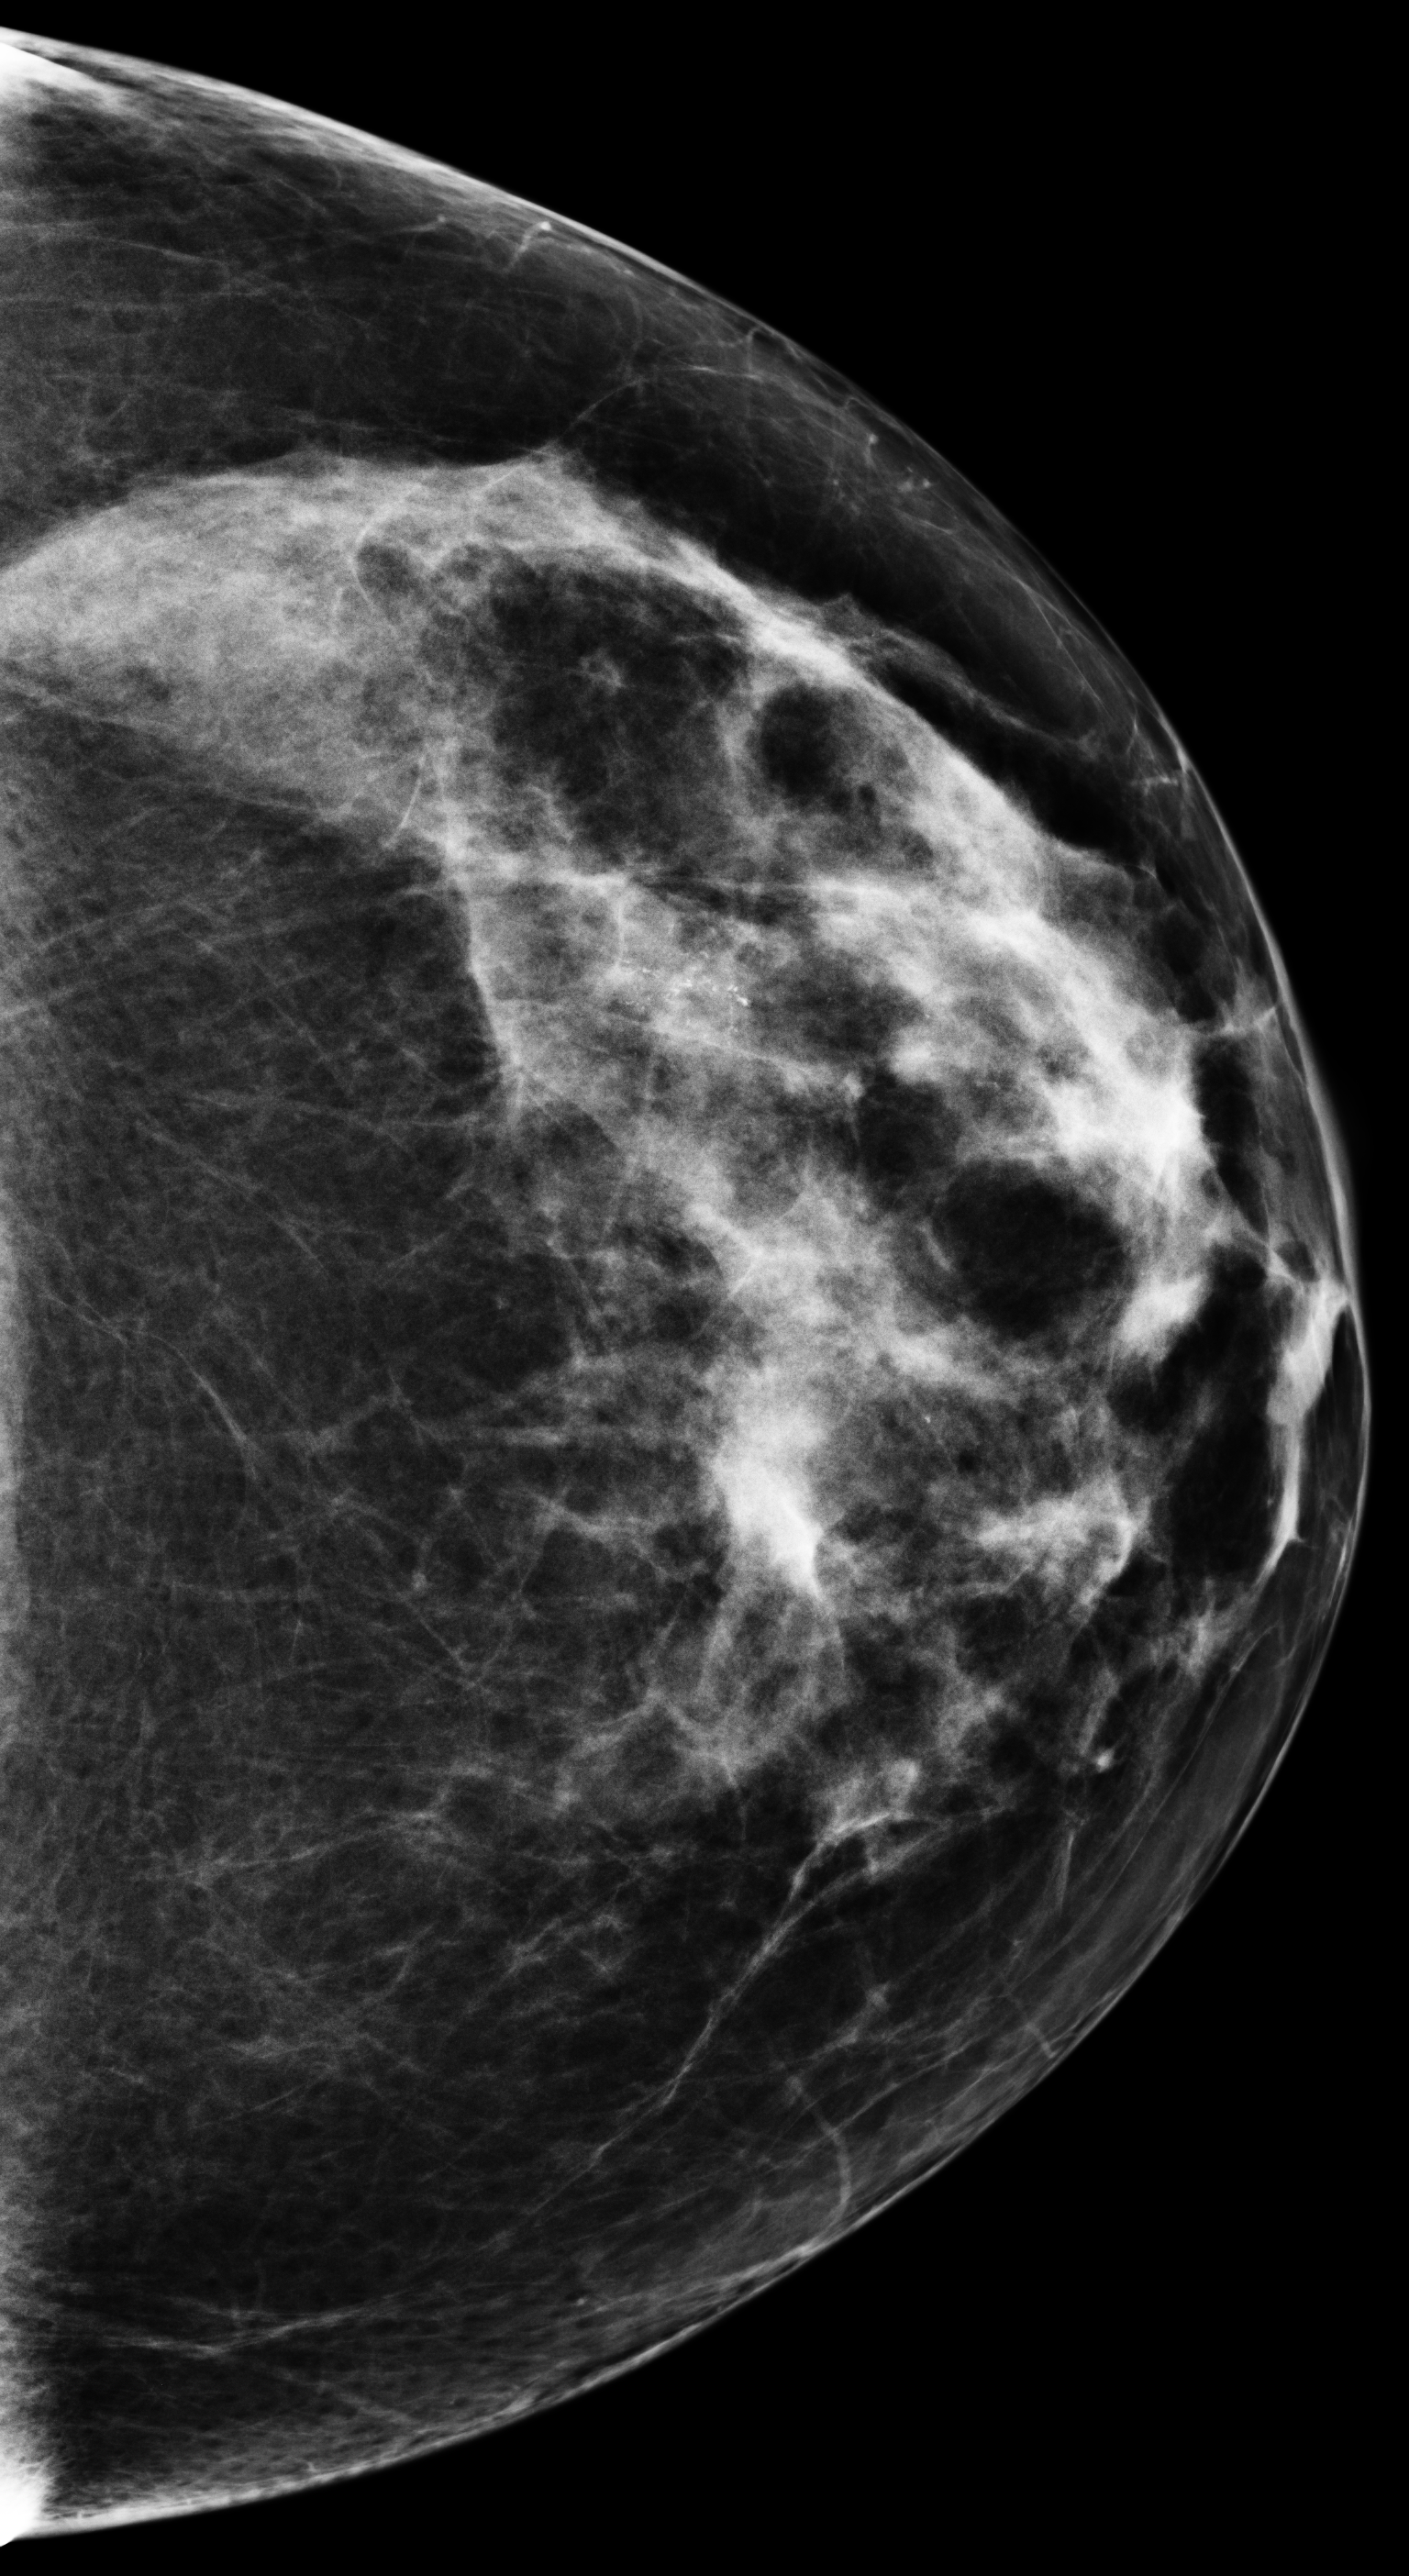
This is the craniocaudal view of the left breast.
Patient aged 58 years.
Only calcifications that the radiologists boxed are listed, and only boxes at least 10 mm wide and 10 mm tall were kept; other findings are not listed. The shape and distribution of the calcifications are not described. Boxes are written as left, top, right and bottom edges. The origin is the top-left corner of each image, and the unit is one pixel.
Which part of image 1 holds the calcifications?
In image 1, one box marks calcifications, at {"left": 584, "top": 924, "right": 774, "bottom": 1061}.
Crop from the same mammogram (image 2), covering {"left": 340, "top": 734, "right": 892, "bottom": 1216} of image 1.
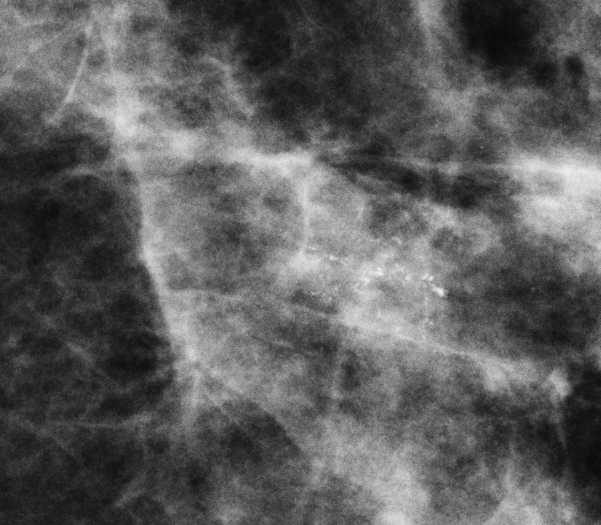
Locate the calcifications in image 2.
Within this crop (image 2) the box around the marked calcifications lies at {"left": 266, "top": 207, "right": 473, "bottom": 357}.